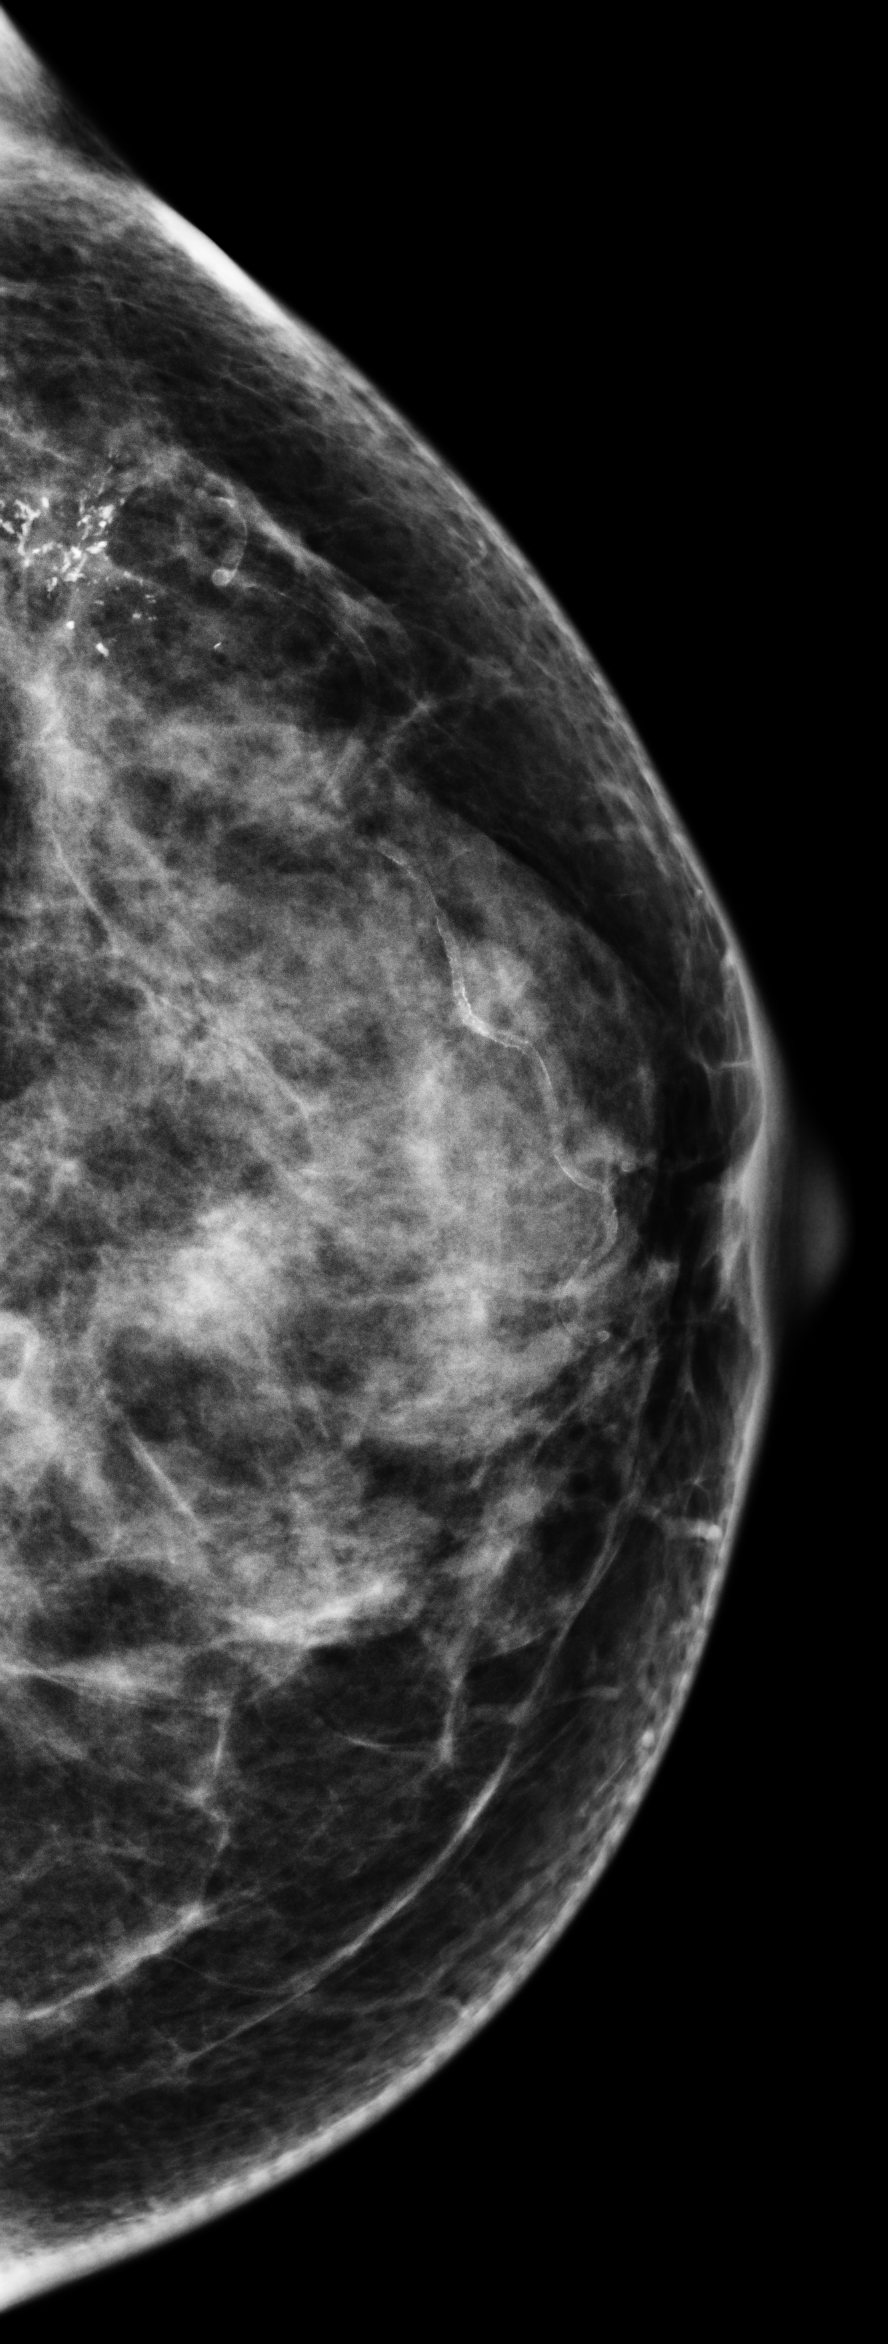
Digital mammography, left breast, CC projection.
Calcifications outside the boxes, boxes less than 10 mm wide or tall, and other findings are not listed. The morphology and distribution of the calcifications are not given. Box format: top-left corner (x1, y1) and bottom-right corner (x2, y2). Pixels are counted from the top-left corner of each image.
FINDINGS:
Microcalcifications are marked in image 1 (one box): (x1=9, y1=438, x2=173, y2=668).
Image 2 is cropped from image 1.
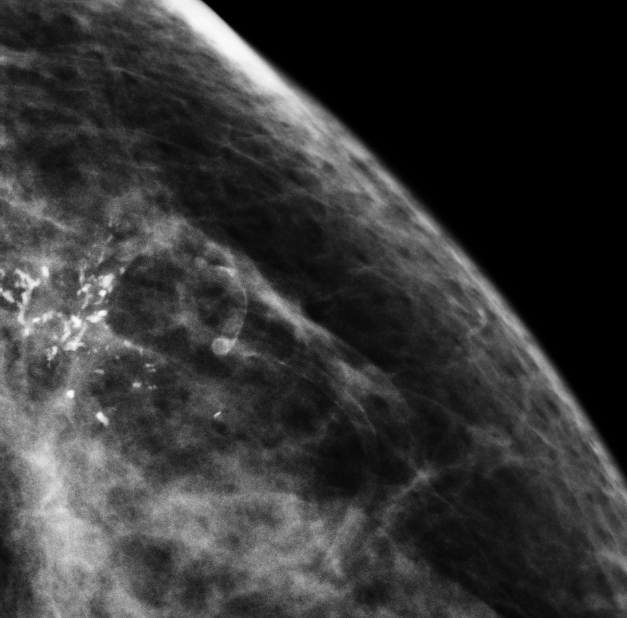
The marked calcifications lie within (x1=9, y1=207, x2=173, y2=437) in image 2.